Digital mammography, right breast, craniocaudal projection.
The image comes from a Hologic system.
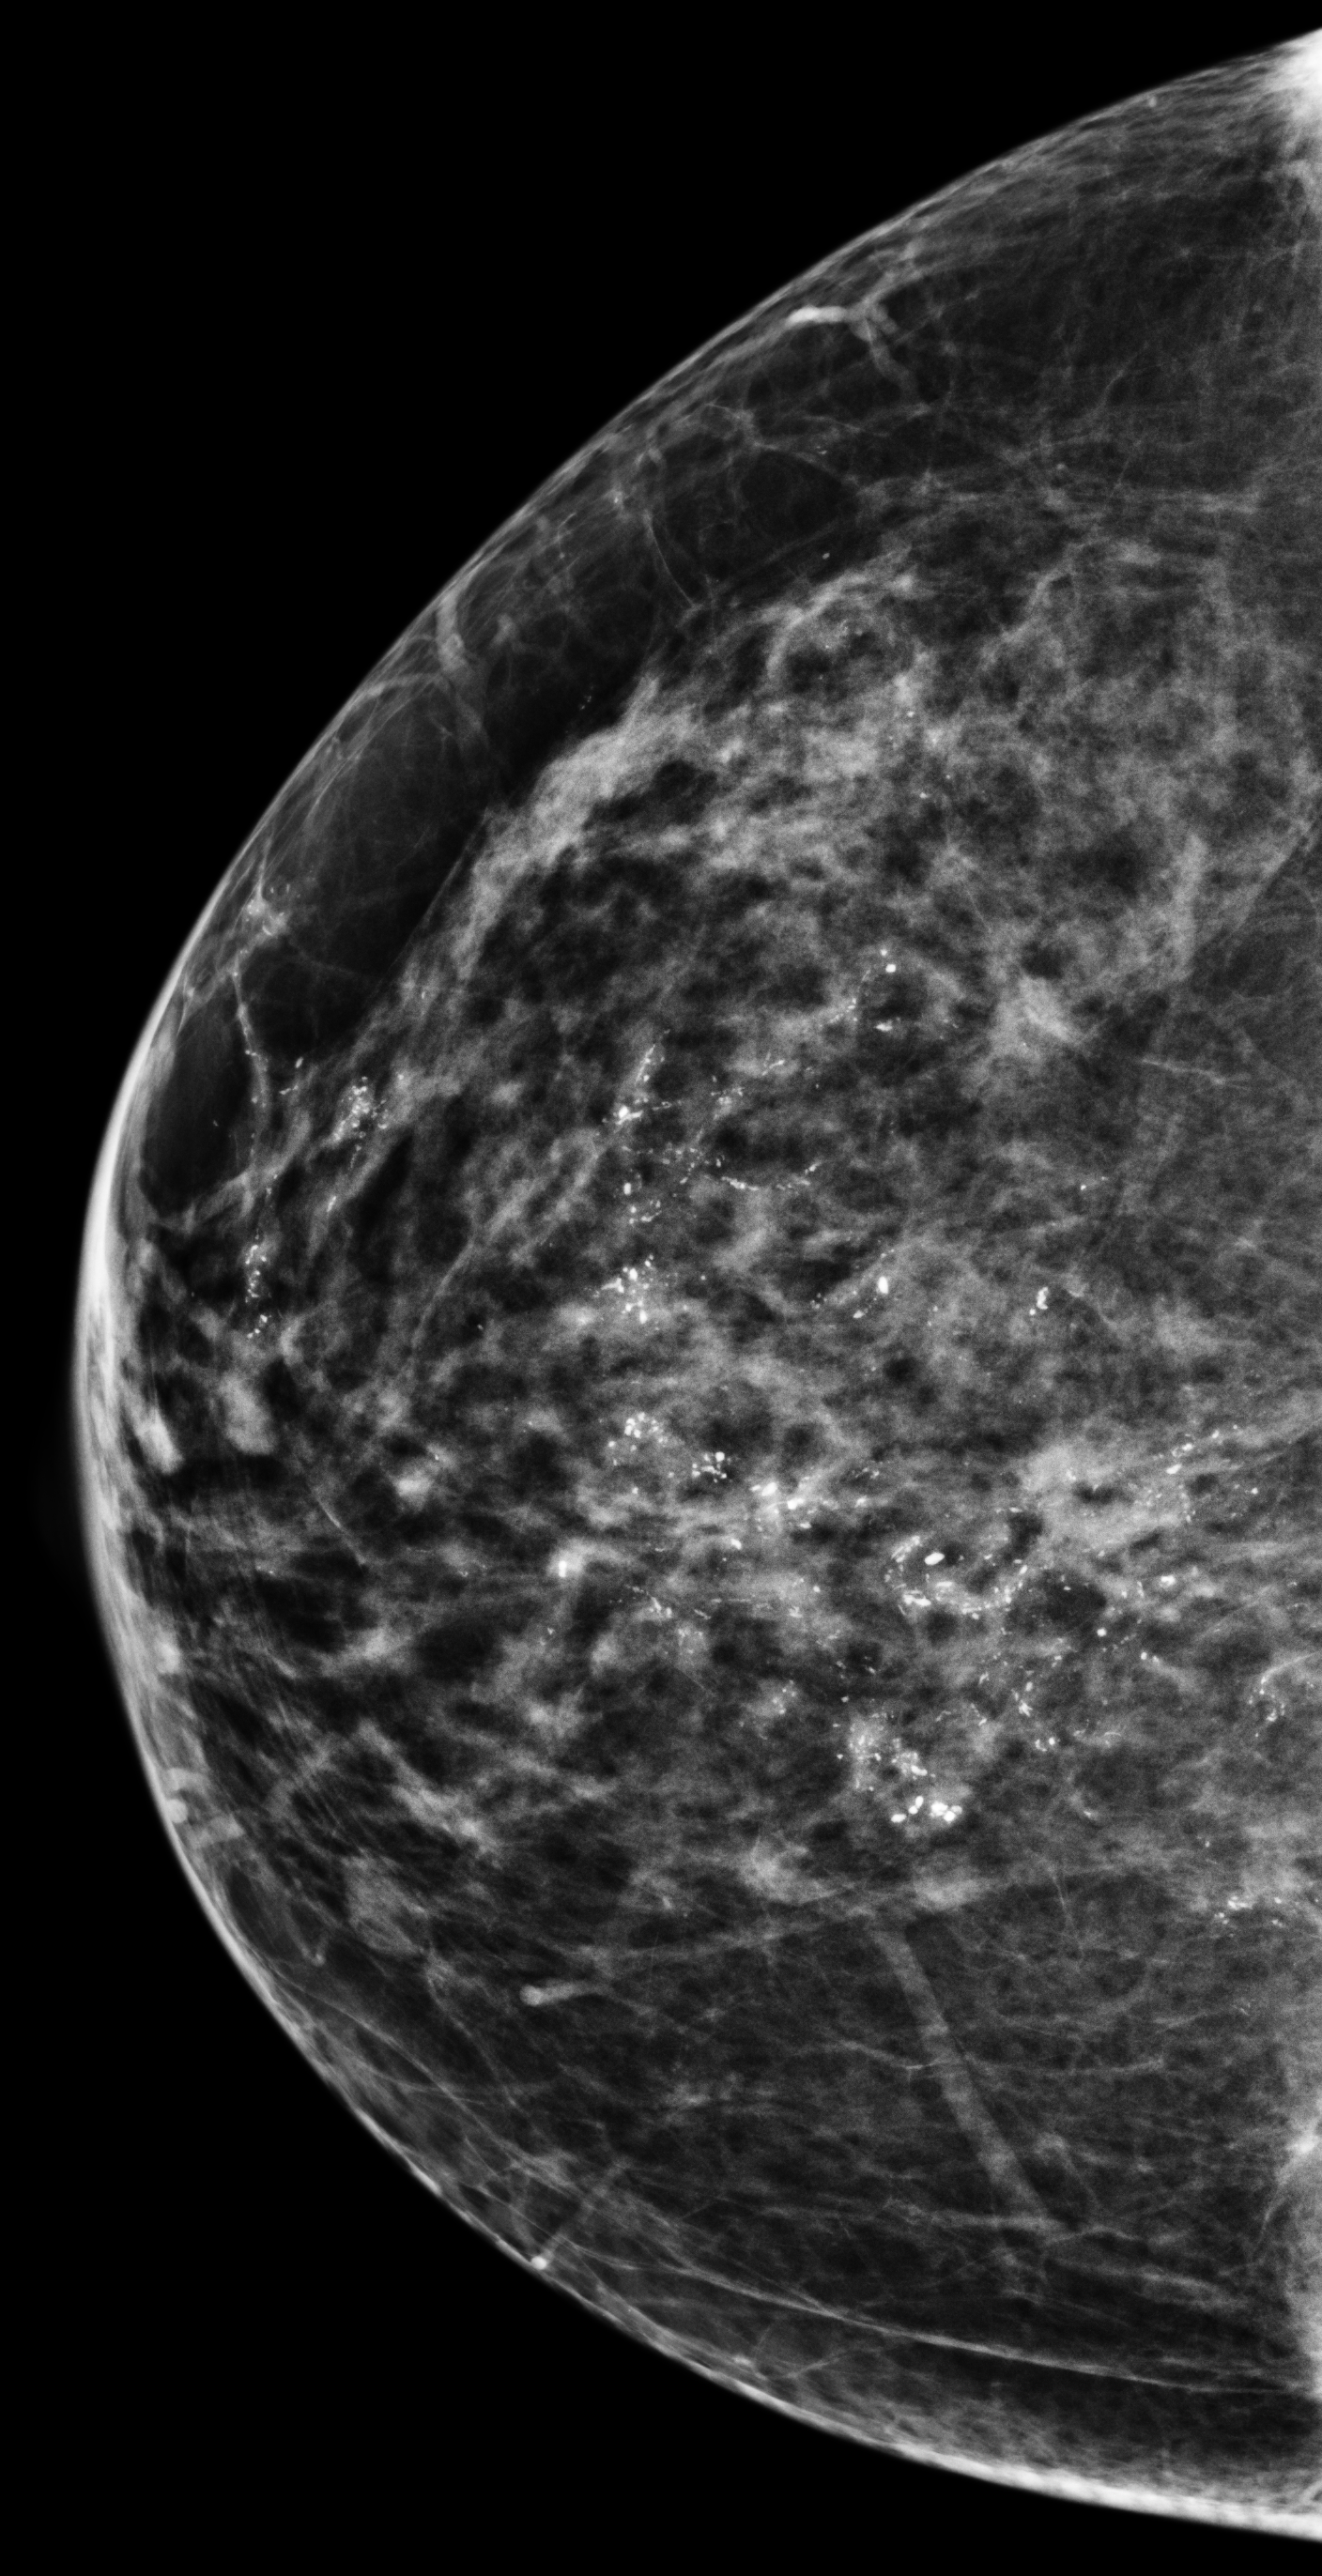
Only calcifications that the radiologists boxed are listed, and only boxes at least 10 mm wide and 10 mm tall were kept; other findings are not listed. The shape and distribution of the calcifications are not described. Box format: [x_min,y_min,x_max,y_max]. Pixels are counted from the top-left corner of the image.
Marked: calcifications, at [202,425,1296,2085].